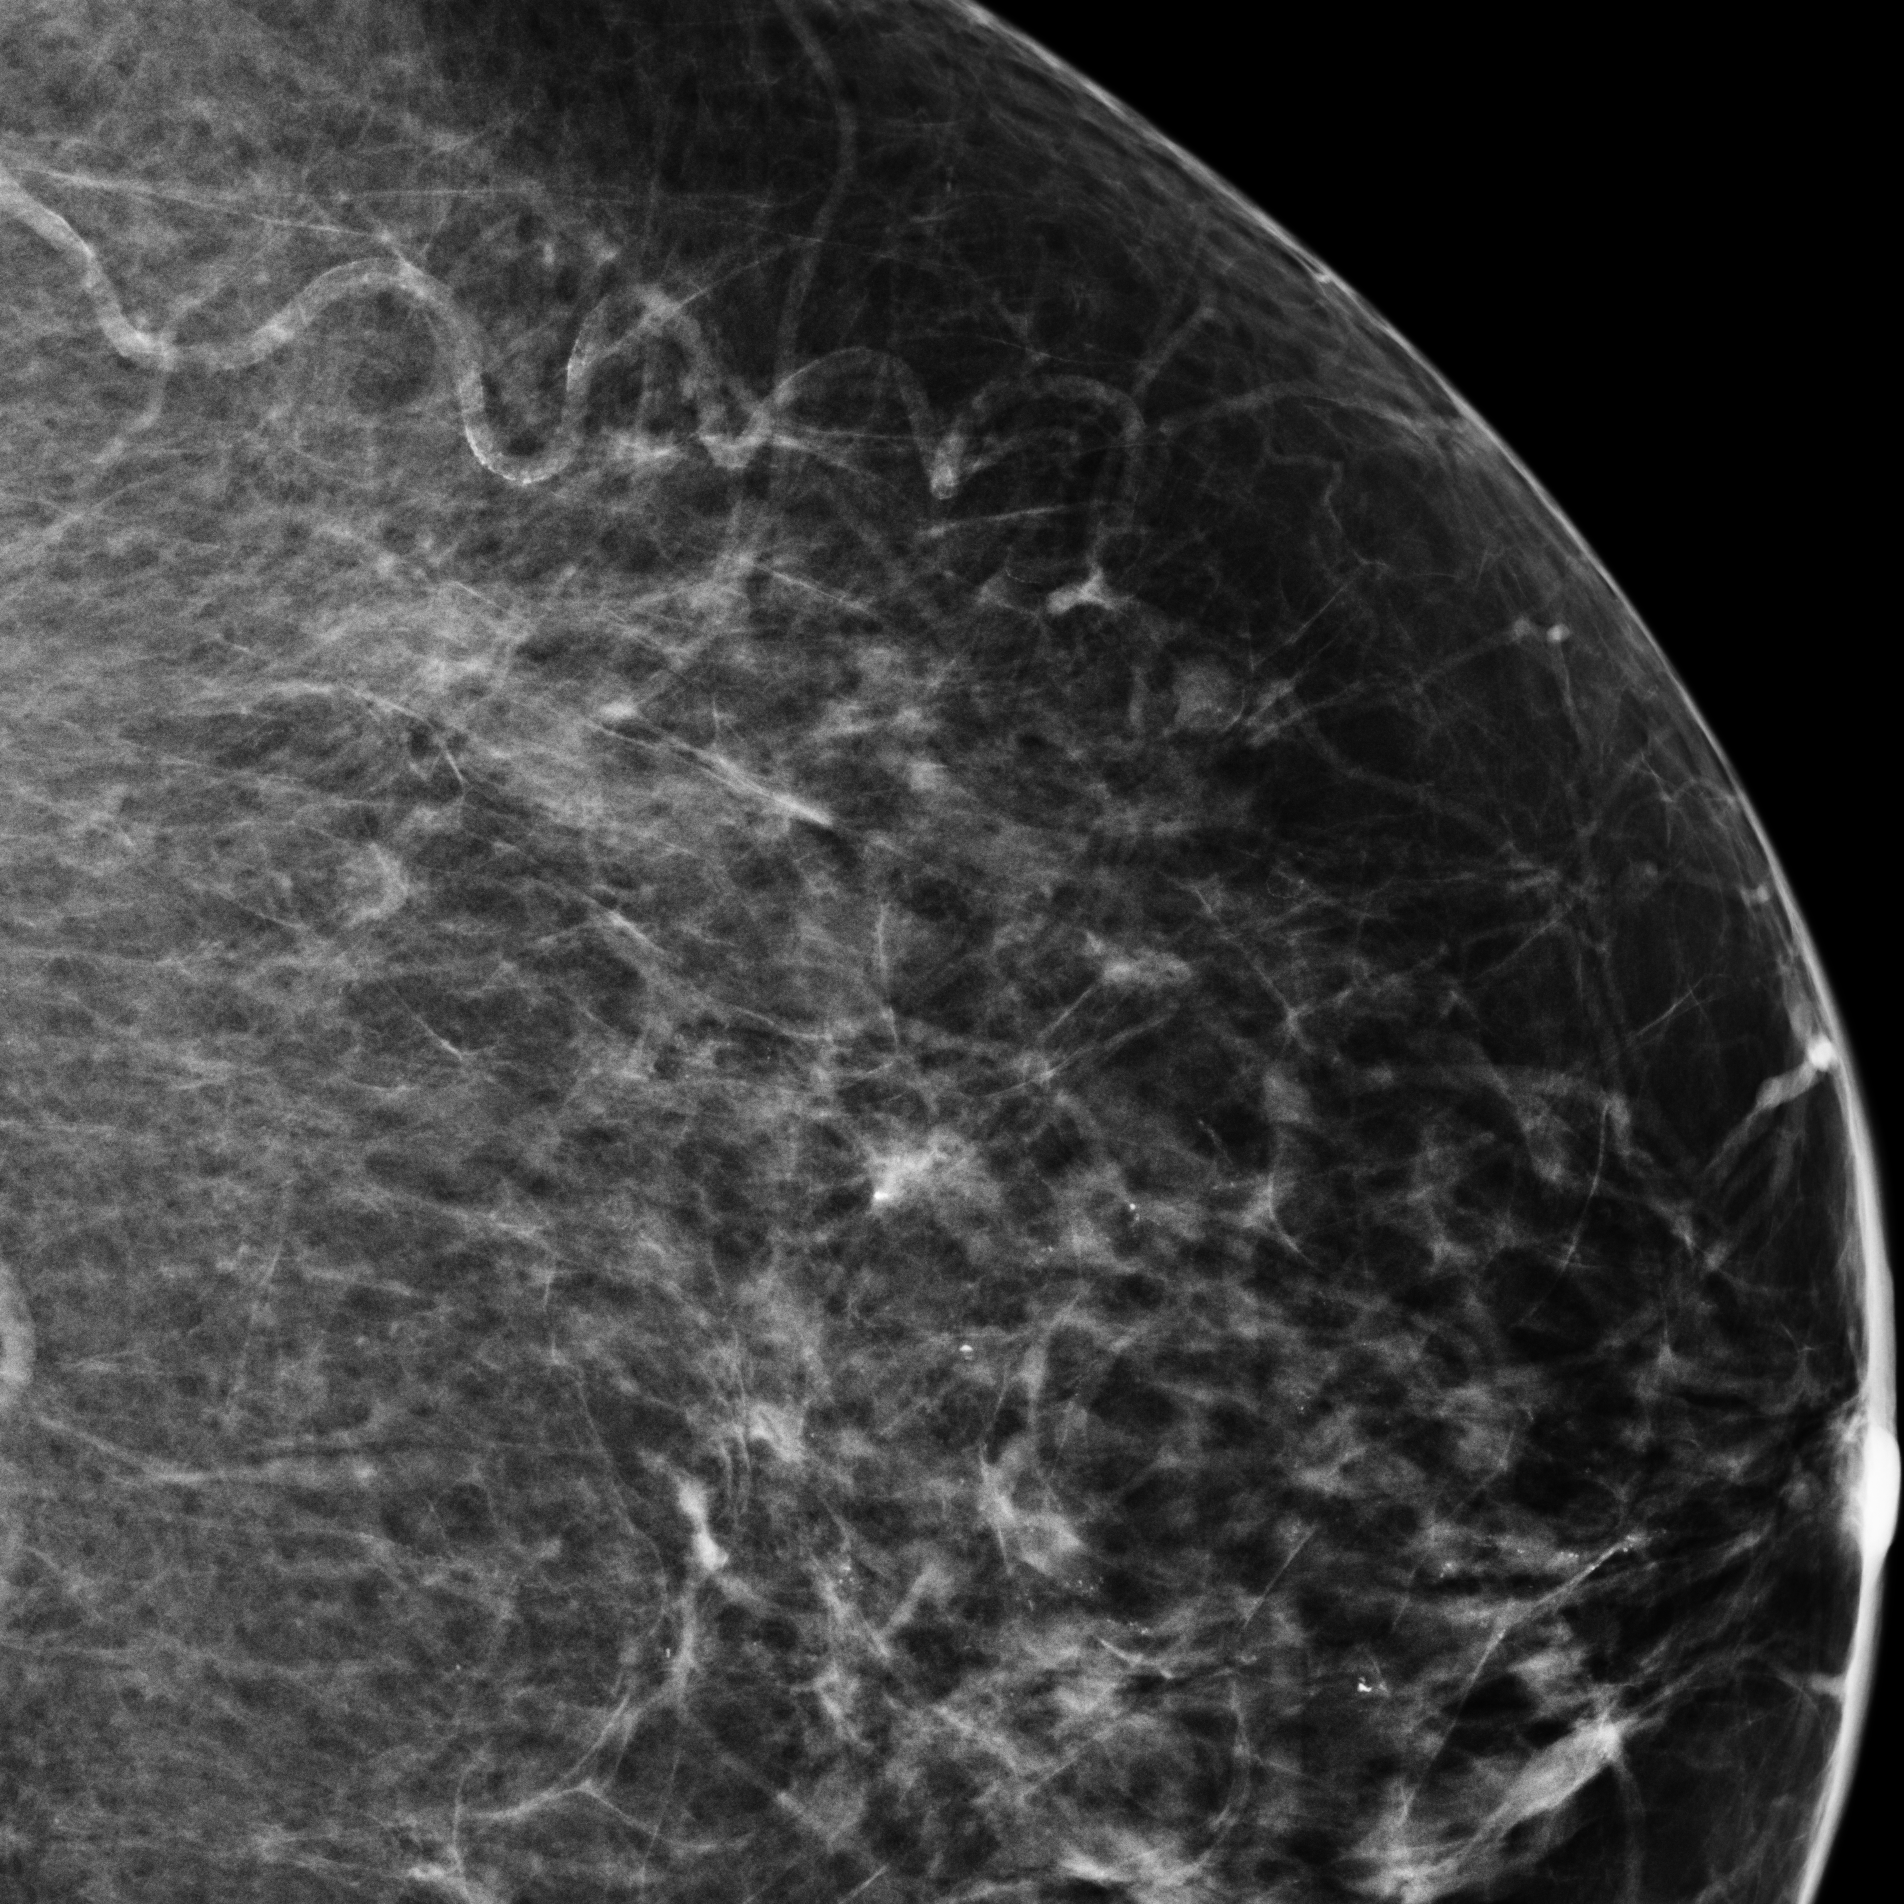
This image is cropped from a mammogram.
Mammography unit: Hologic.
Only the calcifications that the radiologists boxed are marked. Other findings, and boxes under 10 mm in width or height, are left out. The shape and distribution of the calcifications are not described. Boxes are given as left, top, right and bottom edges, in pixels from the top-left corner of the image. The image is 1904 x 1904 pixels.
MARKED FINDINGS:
The radiologists marked microcalcifications: {"left": 624, "top": 1195, "right": 1773, "bottom": 1665}.